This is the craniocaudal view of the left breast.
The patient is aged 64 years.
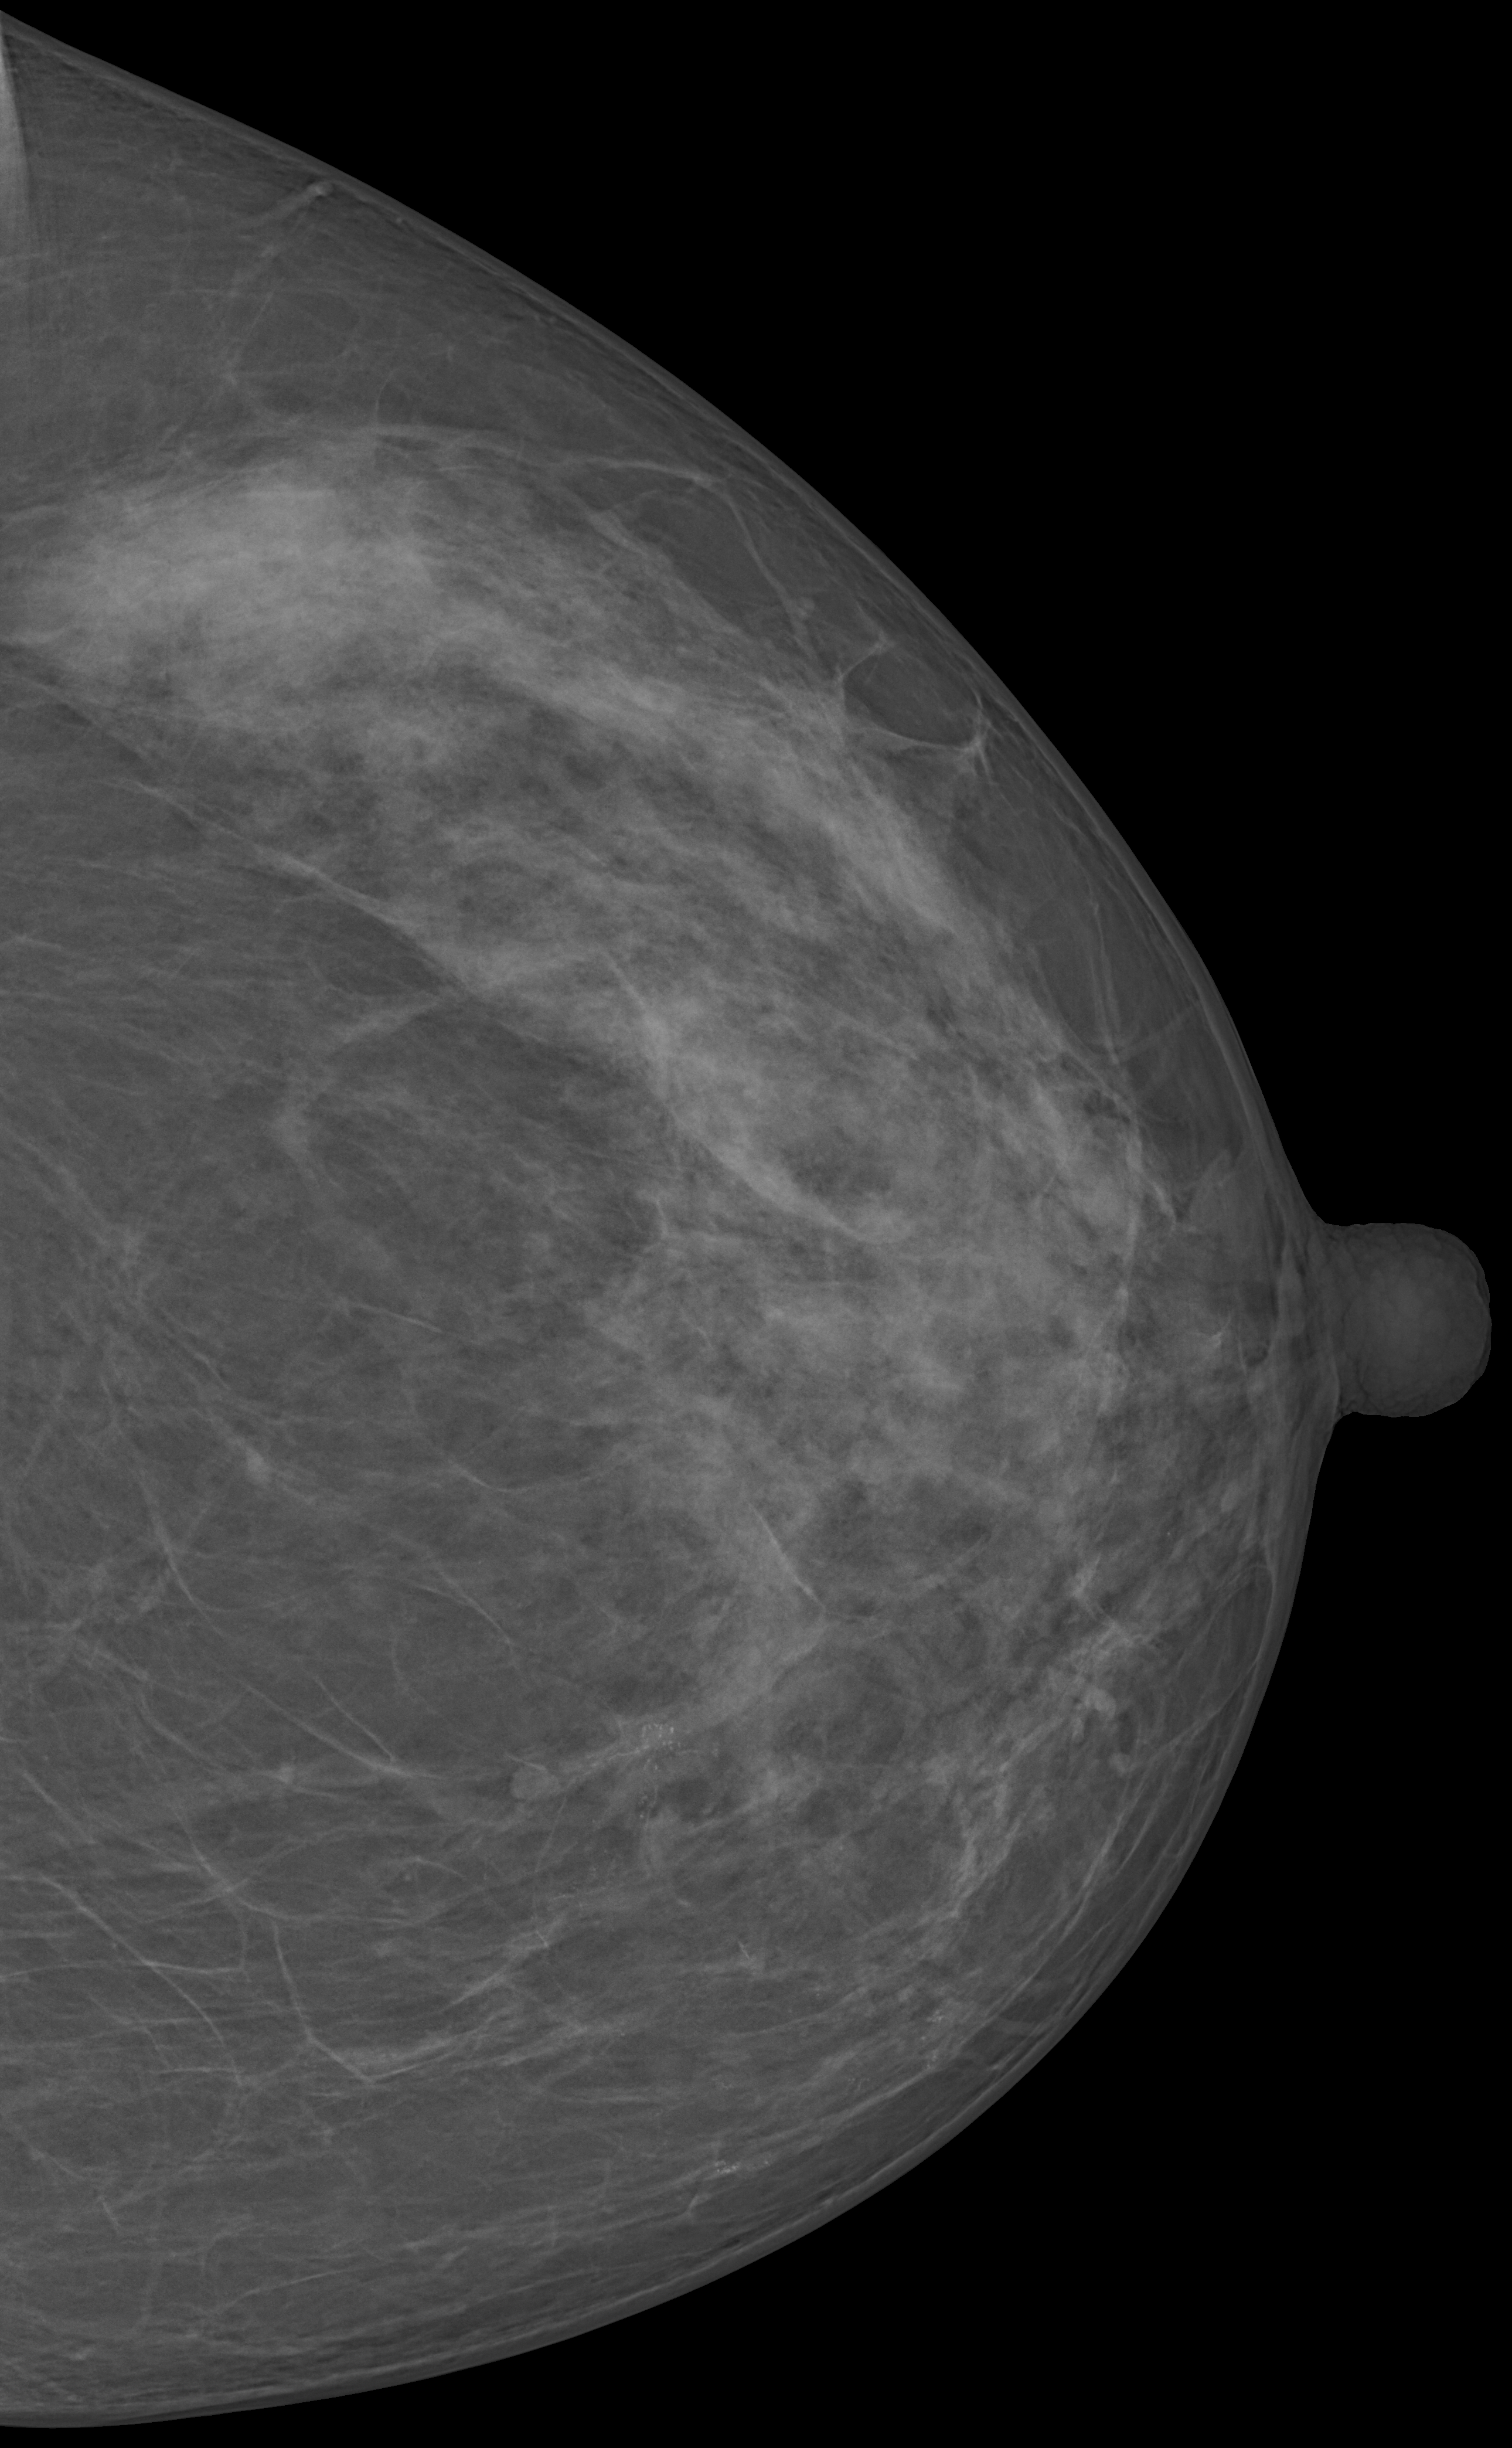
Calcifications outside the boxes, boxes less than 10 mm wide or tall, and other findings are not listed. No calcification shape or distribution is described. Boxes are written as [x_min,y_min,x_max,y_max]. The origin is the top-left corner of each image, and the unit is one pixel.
The radiologists marked microcalcifications in image 1: [460,1699,966,2199].
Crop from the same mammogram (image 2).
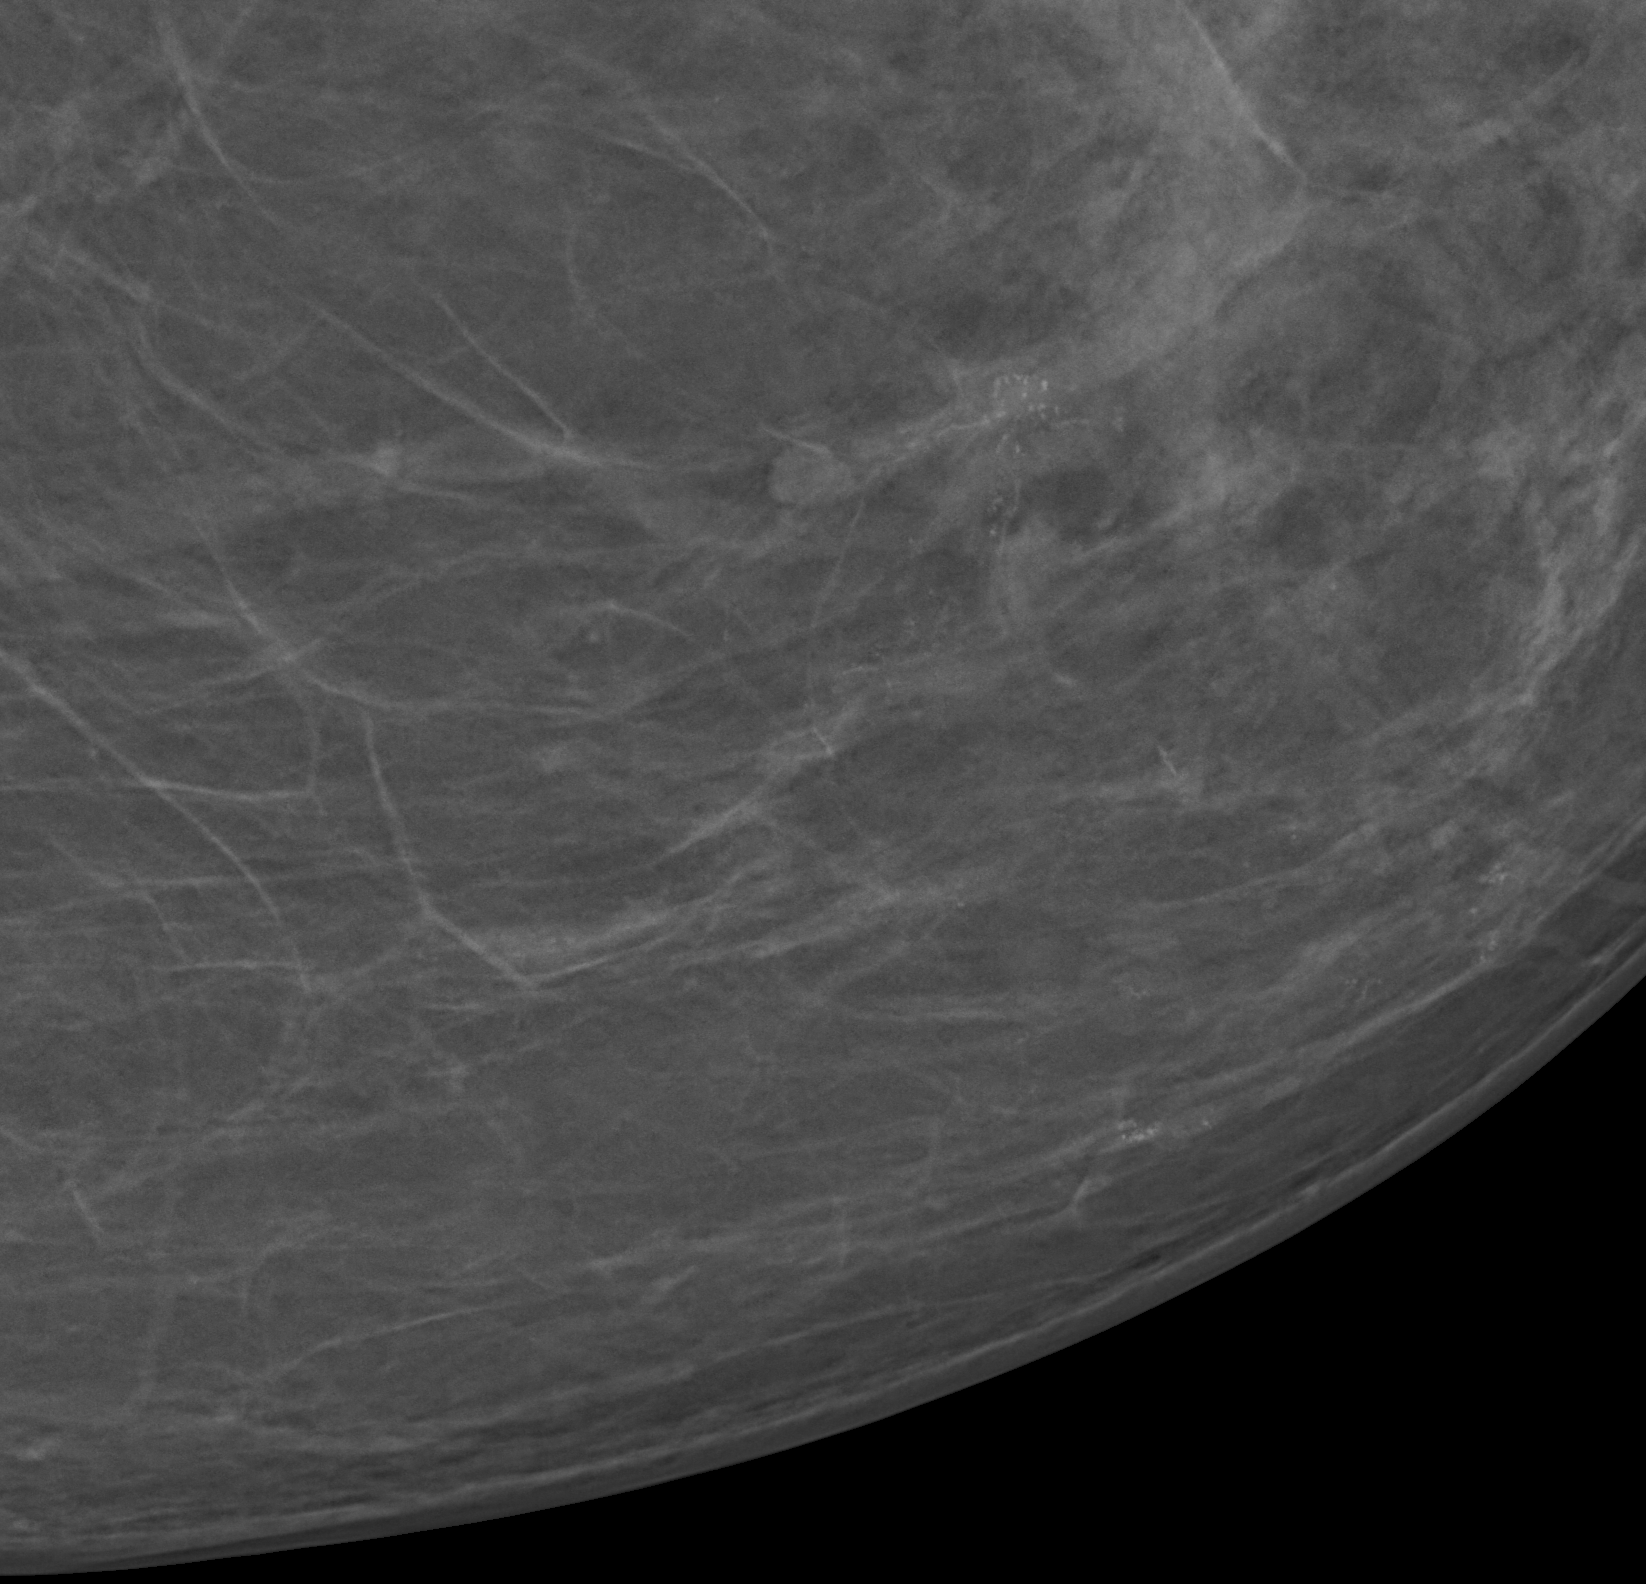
In image 2, the box around the marked calcifications lies at [683,332,1547,1186].